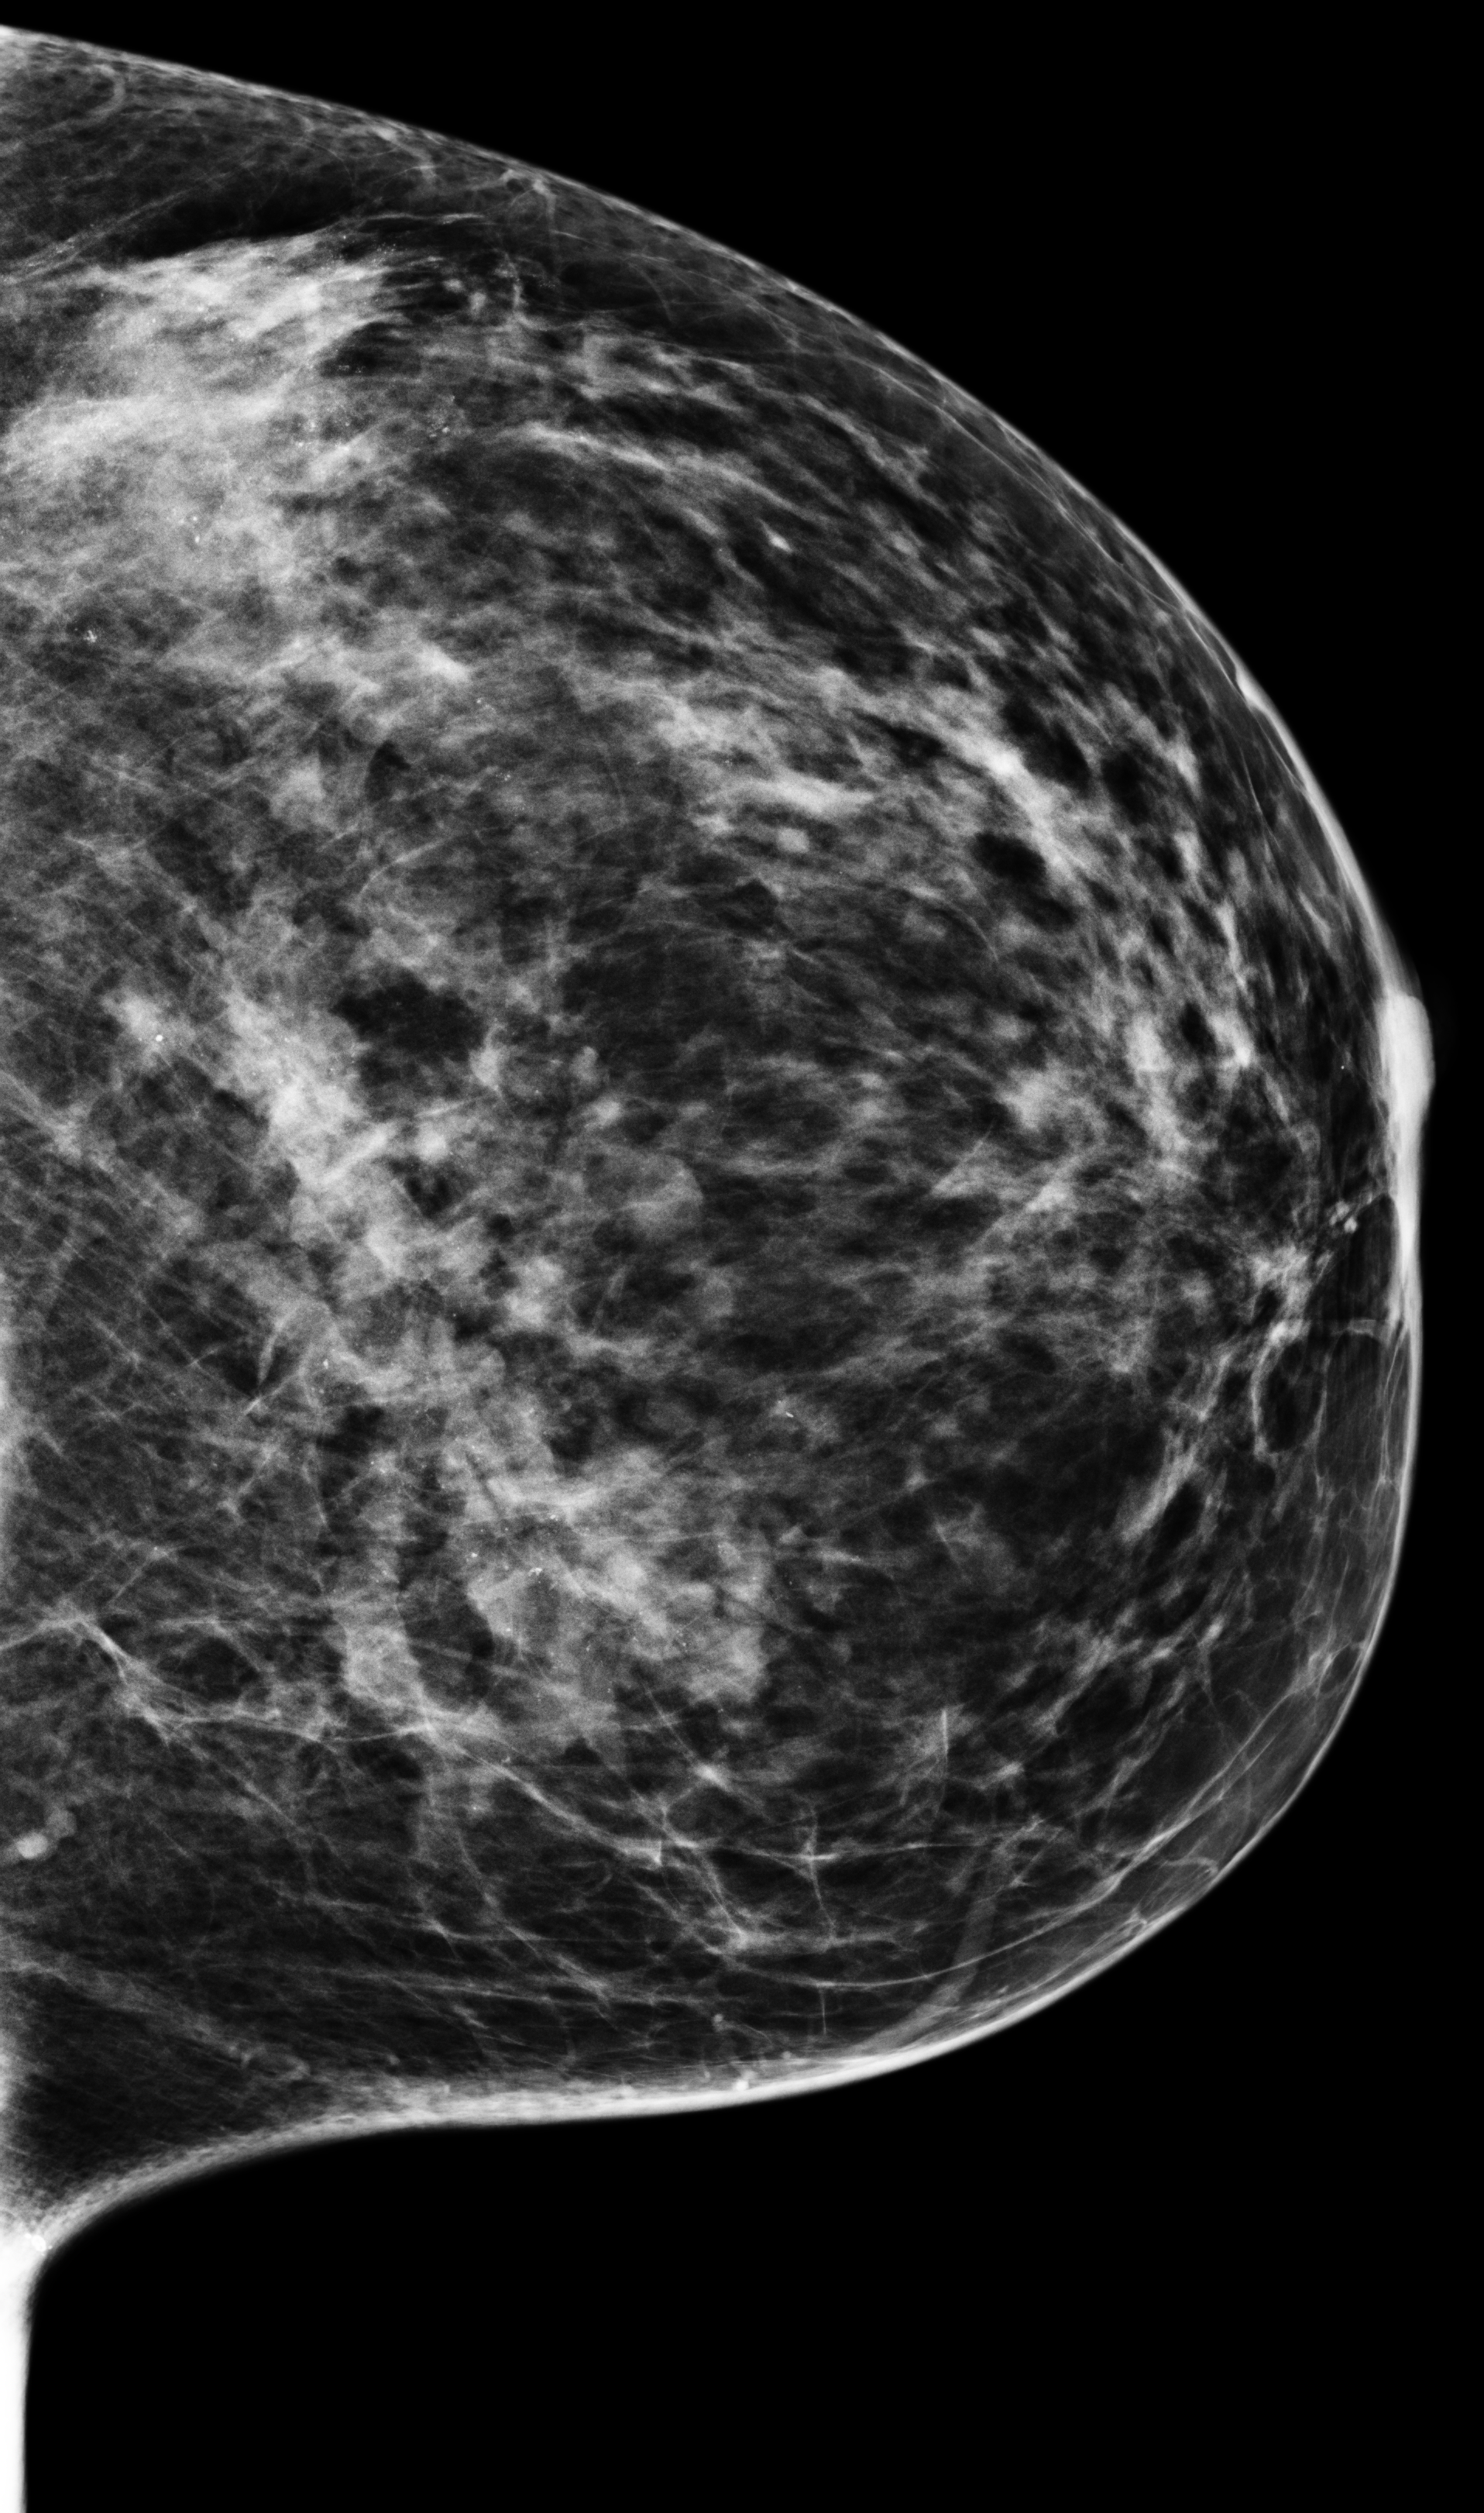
Mammogram of the left breast, craniocaudal view.
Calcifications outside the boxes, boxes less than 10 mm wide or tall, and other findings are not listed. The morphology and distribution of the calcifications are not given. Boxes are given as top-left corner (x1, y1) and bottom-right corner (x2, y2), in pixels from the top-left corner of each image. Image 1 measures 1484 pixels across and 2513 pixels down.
The radiologists marked calcifications in image 1: (x1=29, y1=218, x2=554, y2=748) and (x1=119, y1=923, x2=777, y2=1714).
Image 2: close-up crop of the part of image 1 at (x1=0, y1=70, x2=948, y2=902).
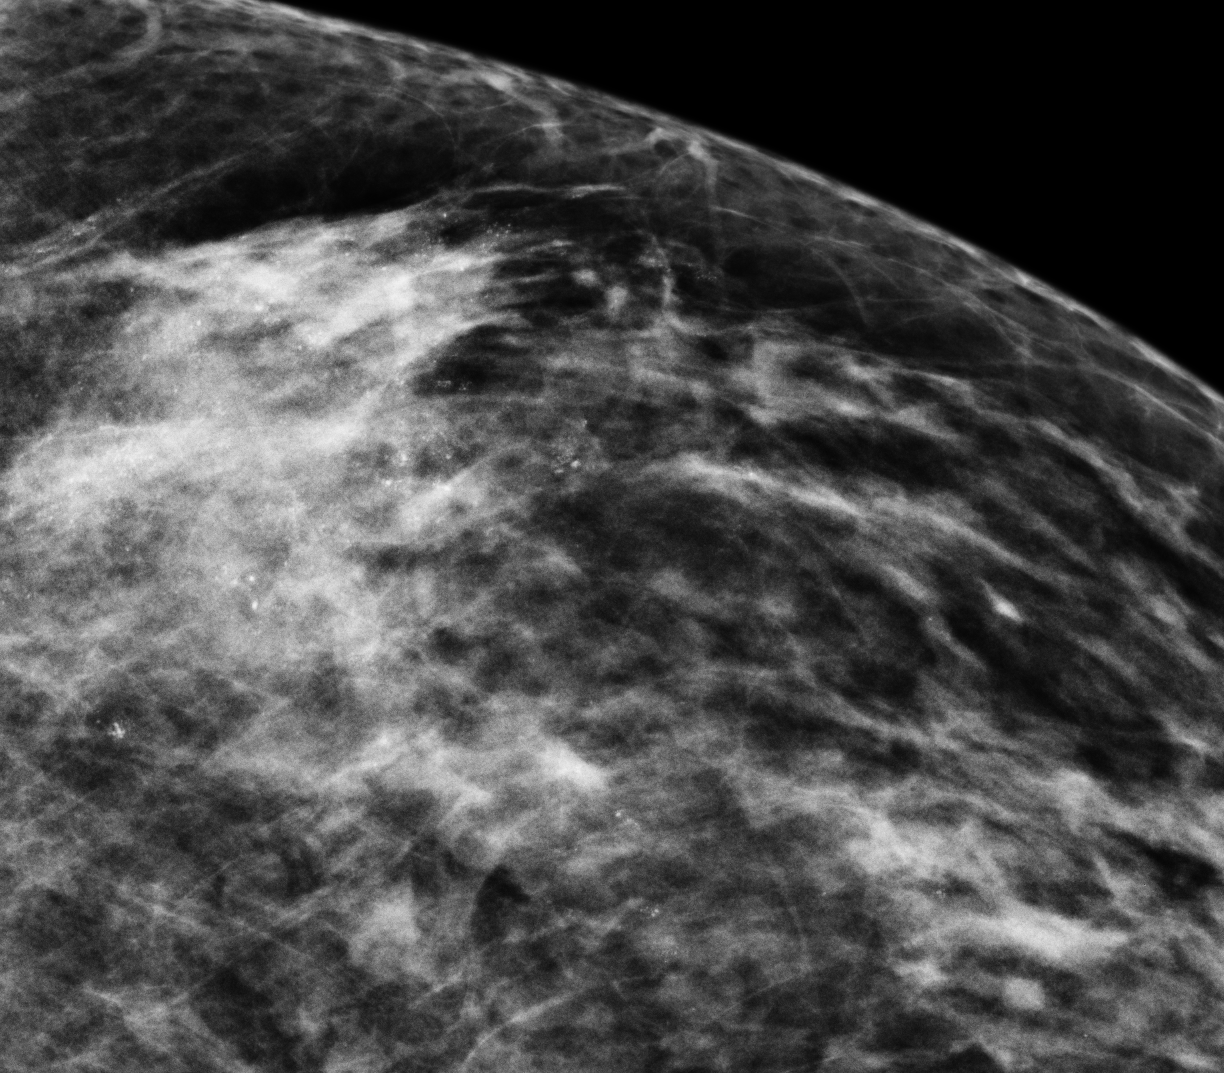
Marked in image 2: calcifications, at (x1=37, y1=191, x2=715, y2=875).
Image 2 contains the first of the boxes listed for image 1.
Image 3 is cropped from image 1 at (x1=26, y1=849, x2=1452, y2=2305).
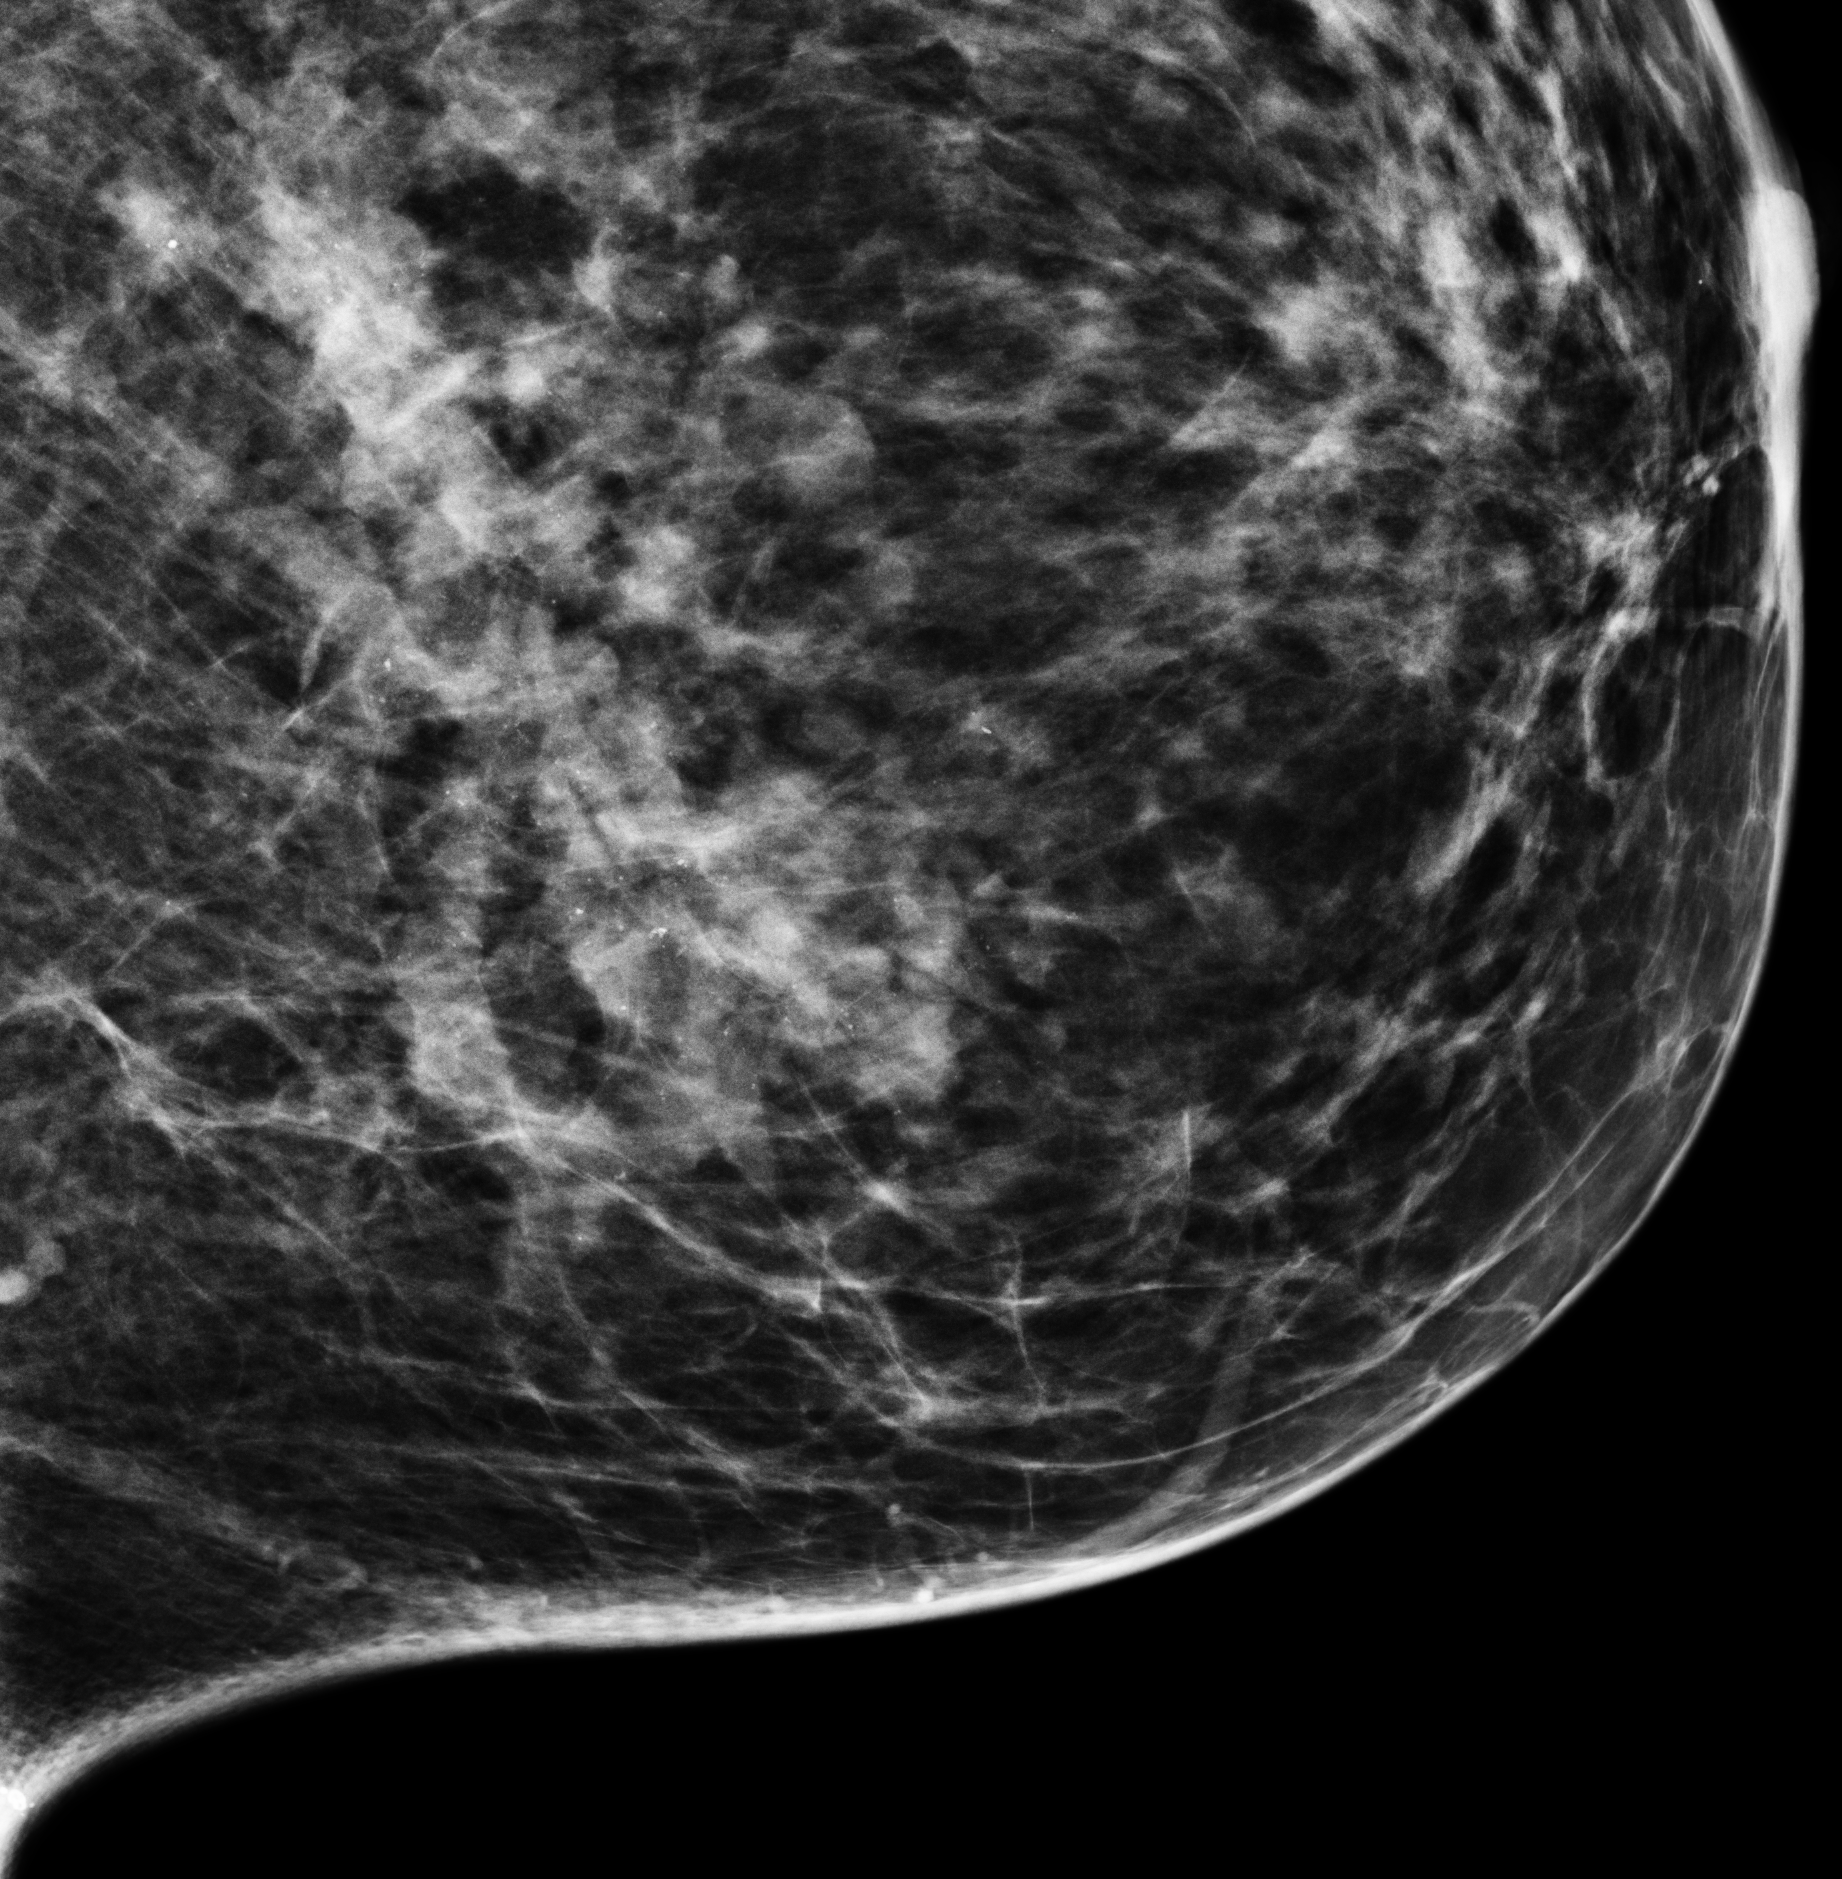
In image 3, the box around the marked calcifications lies at (x1=120, y1=96, x2=970, y2=1117).
Image 3 contains the second of the boxes listed for image 1.